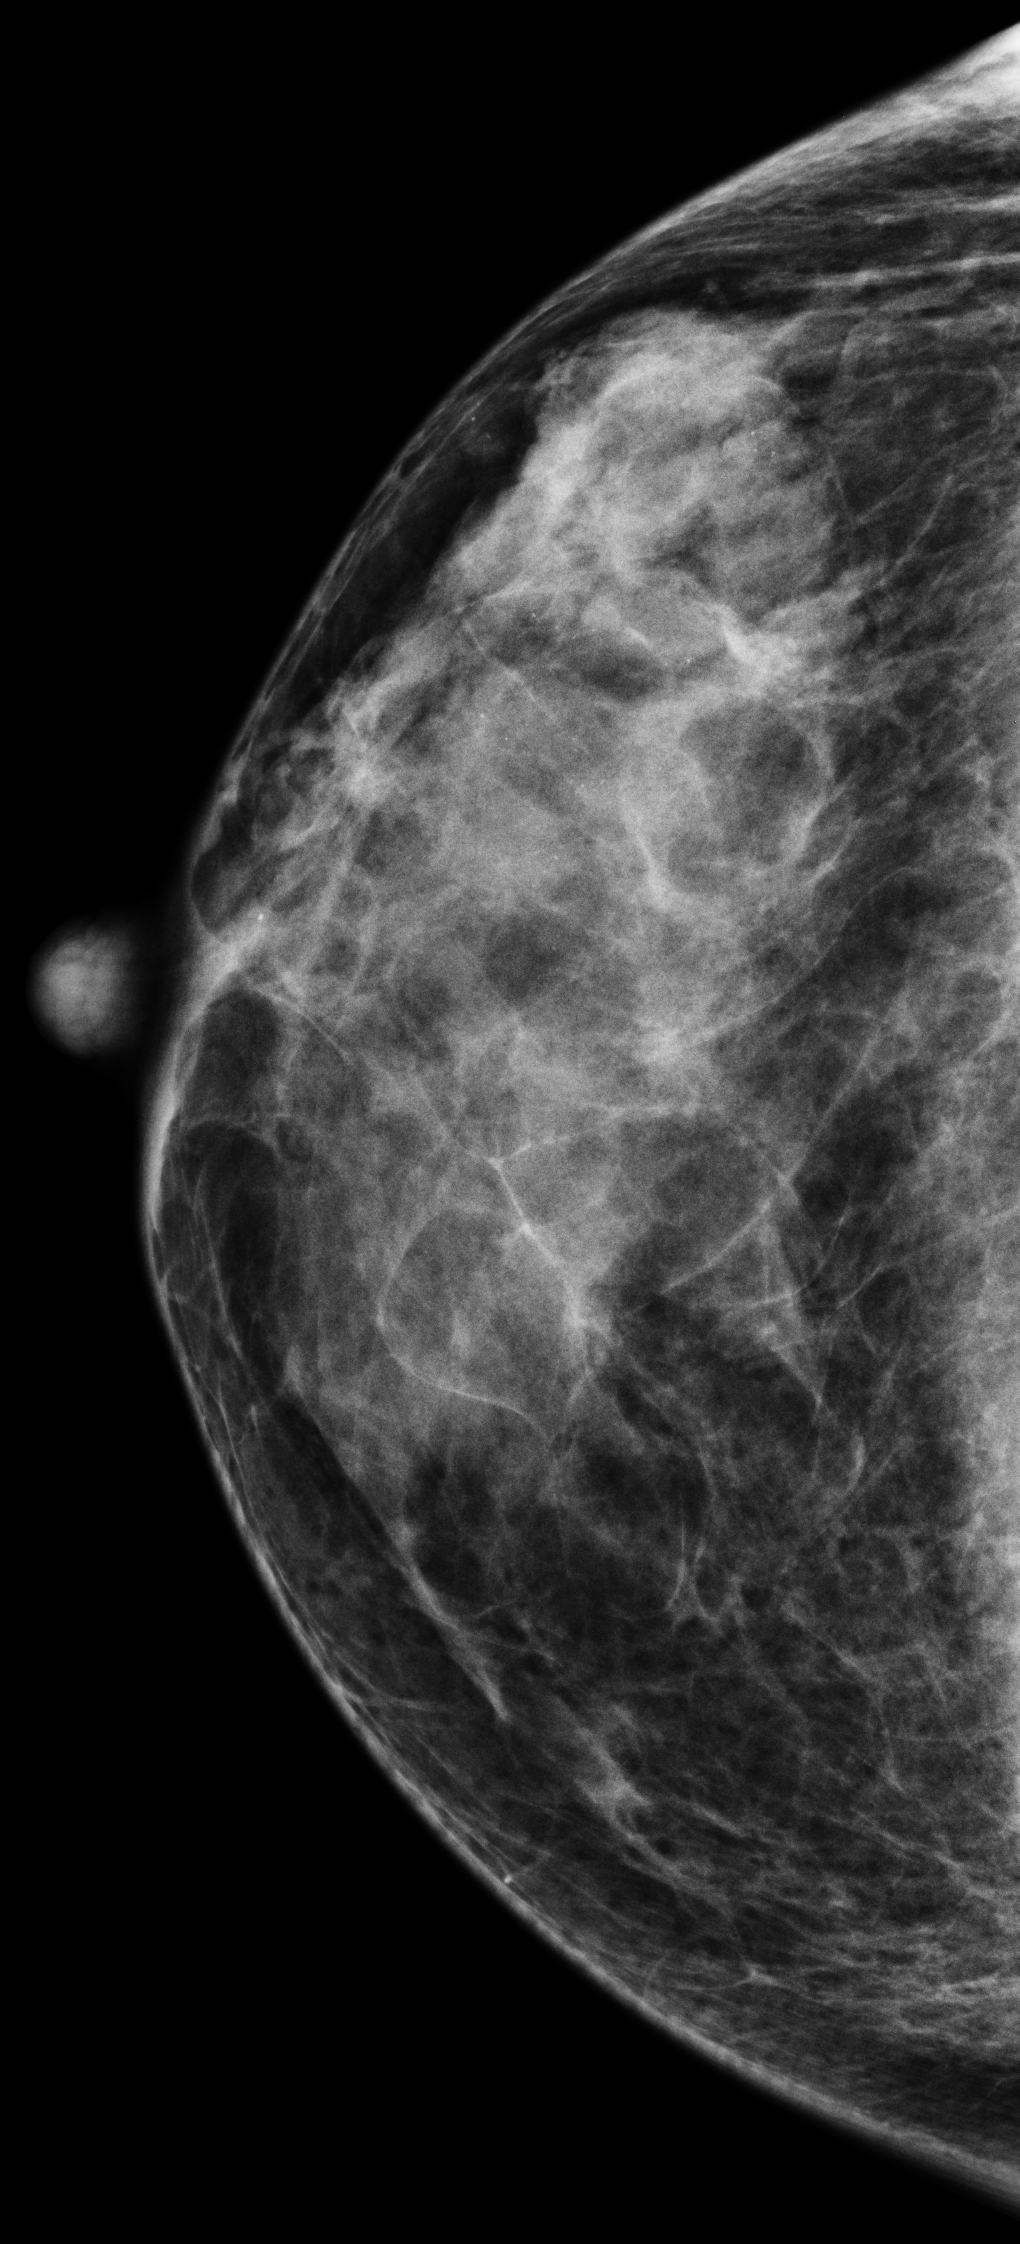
Mammogram of the right breast, craniocaudal (CC) view.
Mammography unit: Hologic.
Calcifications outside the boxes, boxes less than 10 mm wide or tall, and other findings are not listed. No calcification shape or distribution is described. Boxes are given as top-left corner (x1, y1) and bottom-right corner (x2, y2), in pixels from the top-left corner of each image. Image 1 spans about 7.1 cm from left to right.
In image 1, one box marks calcifications, at (x1=539, y1=330, x2=810, y2=660).
Size of the box: about 19 x 23 mm (width x height).
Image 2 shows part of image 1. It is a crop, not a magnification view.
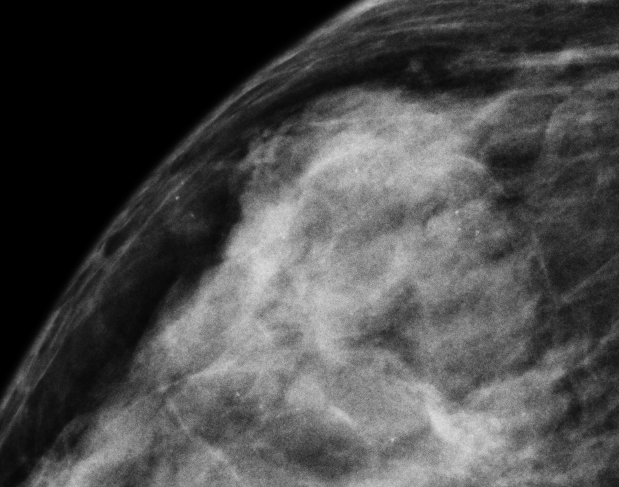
Within this crop (image 2) the box around the marked calcifications lies at (x1=243, y1=109, x2=514, y2=439).